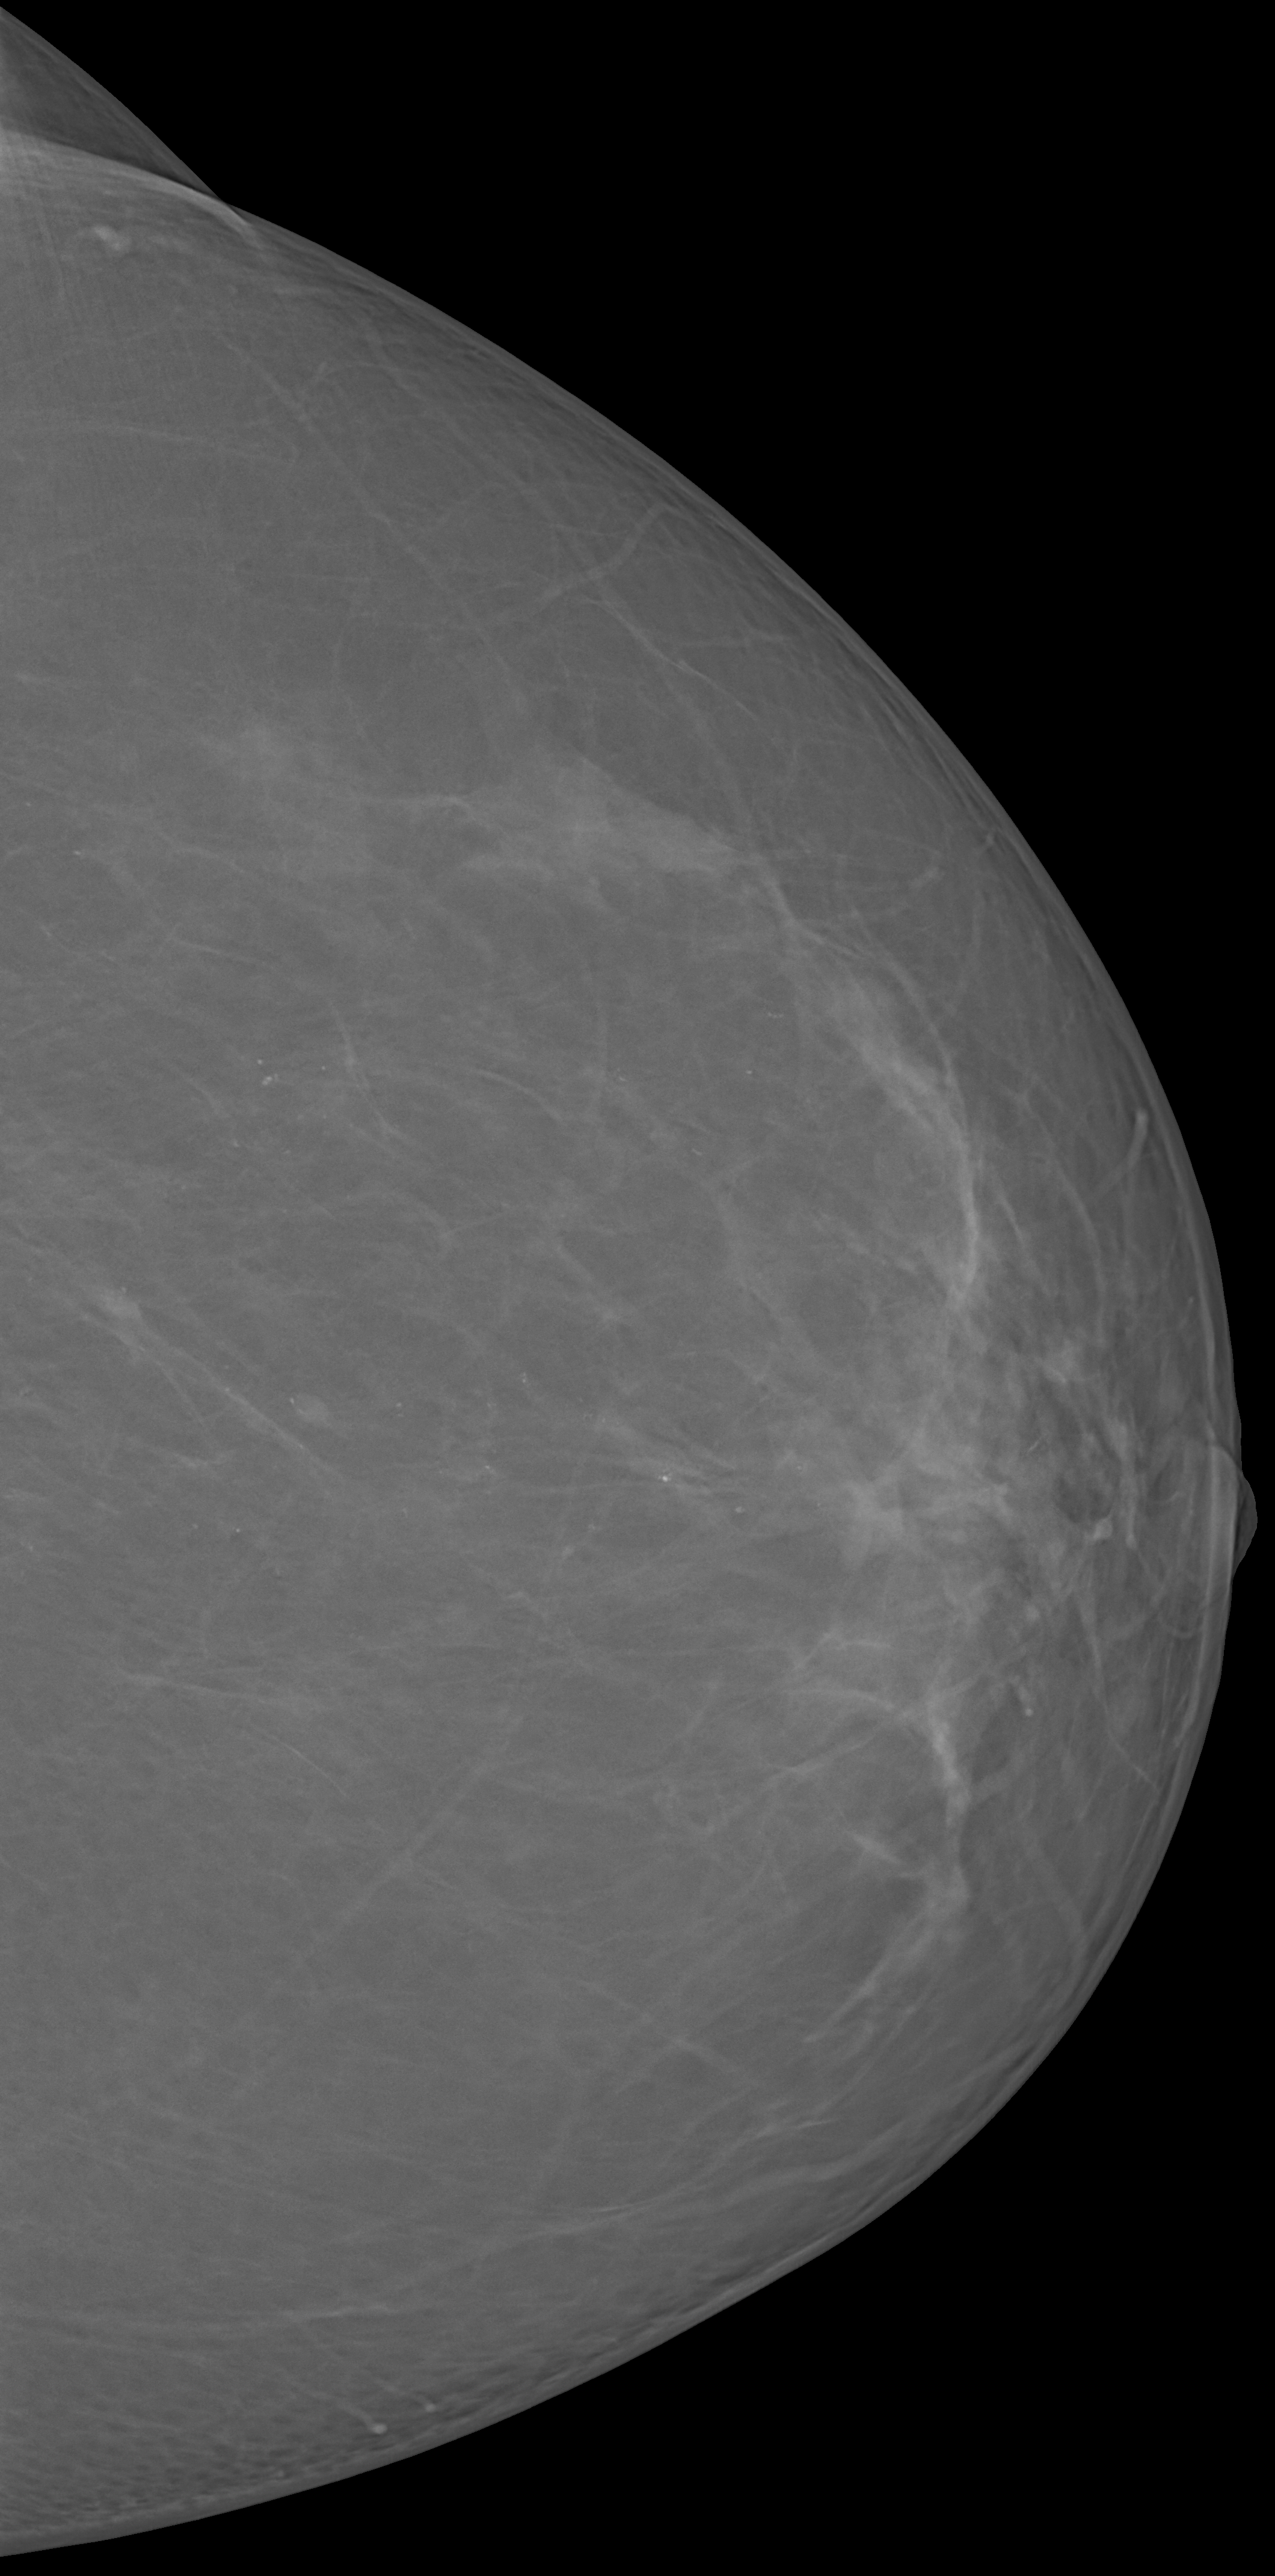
Mammogram of the left breast, CC view.
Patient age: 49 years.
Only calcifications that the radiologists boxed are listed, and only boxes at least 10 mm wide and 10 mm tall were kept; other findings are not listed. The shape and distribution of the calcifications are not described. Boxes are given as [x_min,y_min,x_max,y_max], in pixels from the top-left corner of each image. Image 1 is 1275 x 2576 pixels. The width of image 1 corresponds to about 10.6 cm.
Marked in image 1: microcalcifications, at [29,976,814,1628].
The box measures about 65 x 54 mm (width x height).
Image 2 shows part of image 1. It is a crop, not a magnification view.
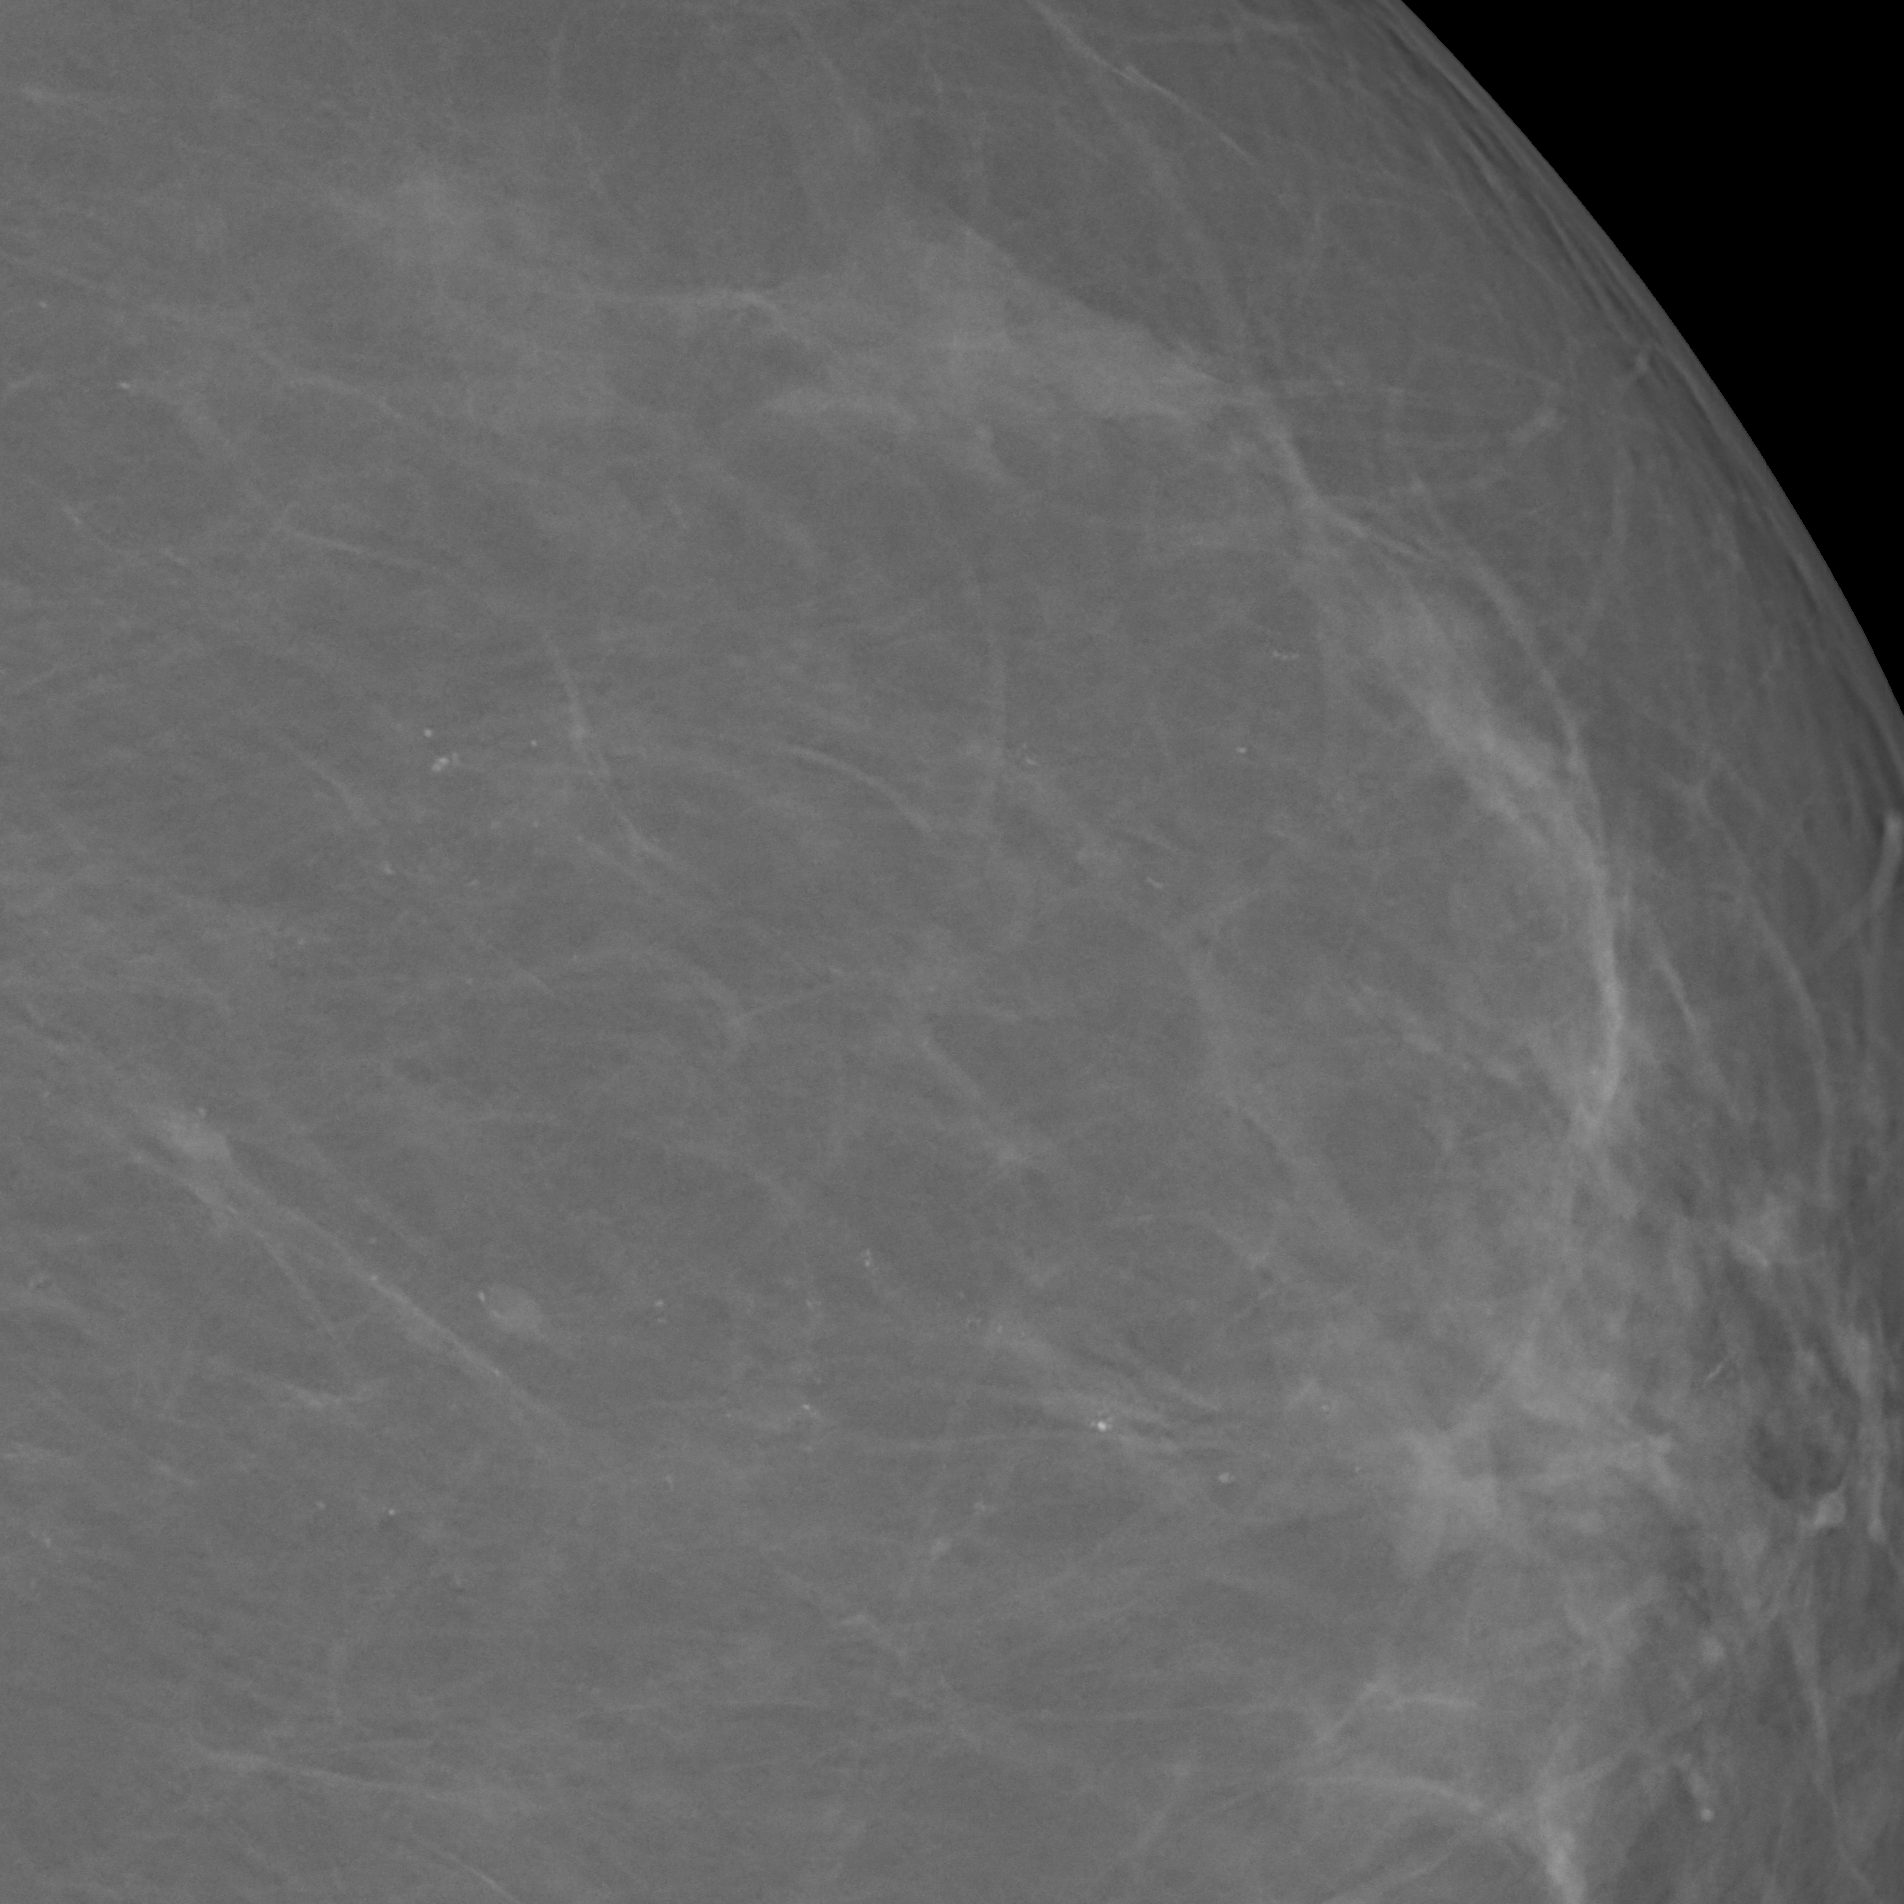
In image 2, the box around the marked calcifications lies at [44,590,1350,1675].